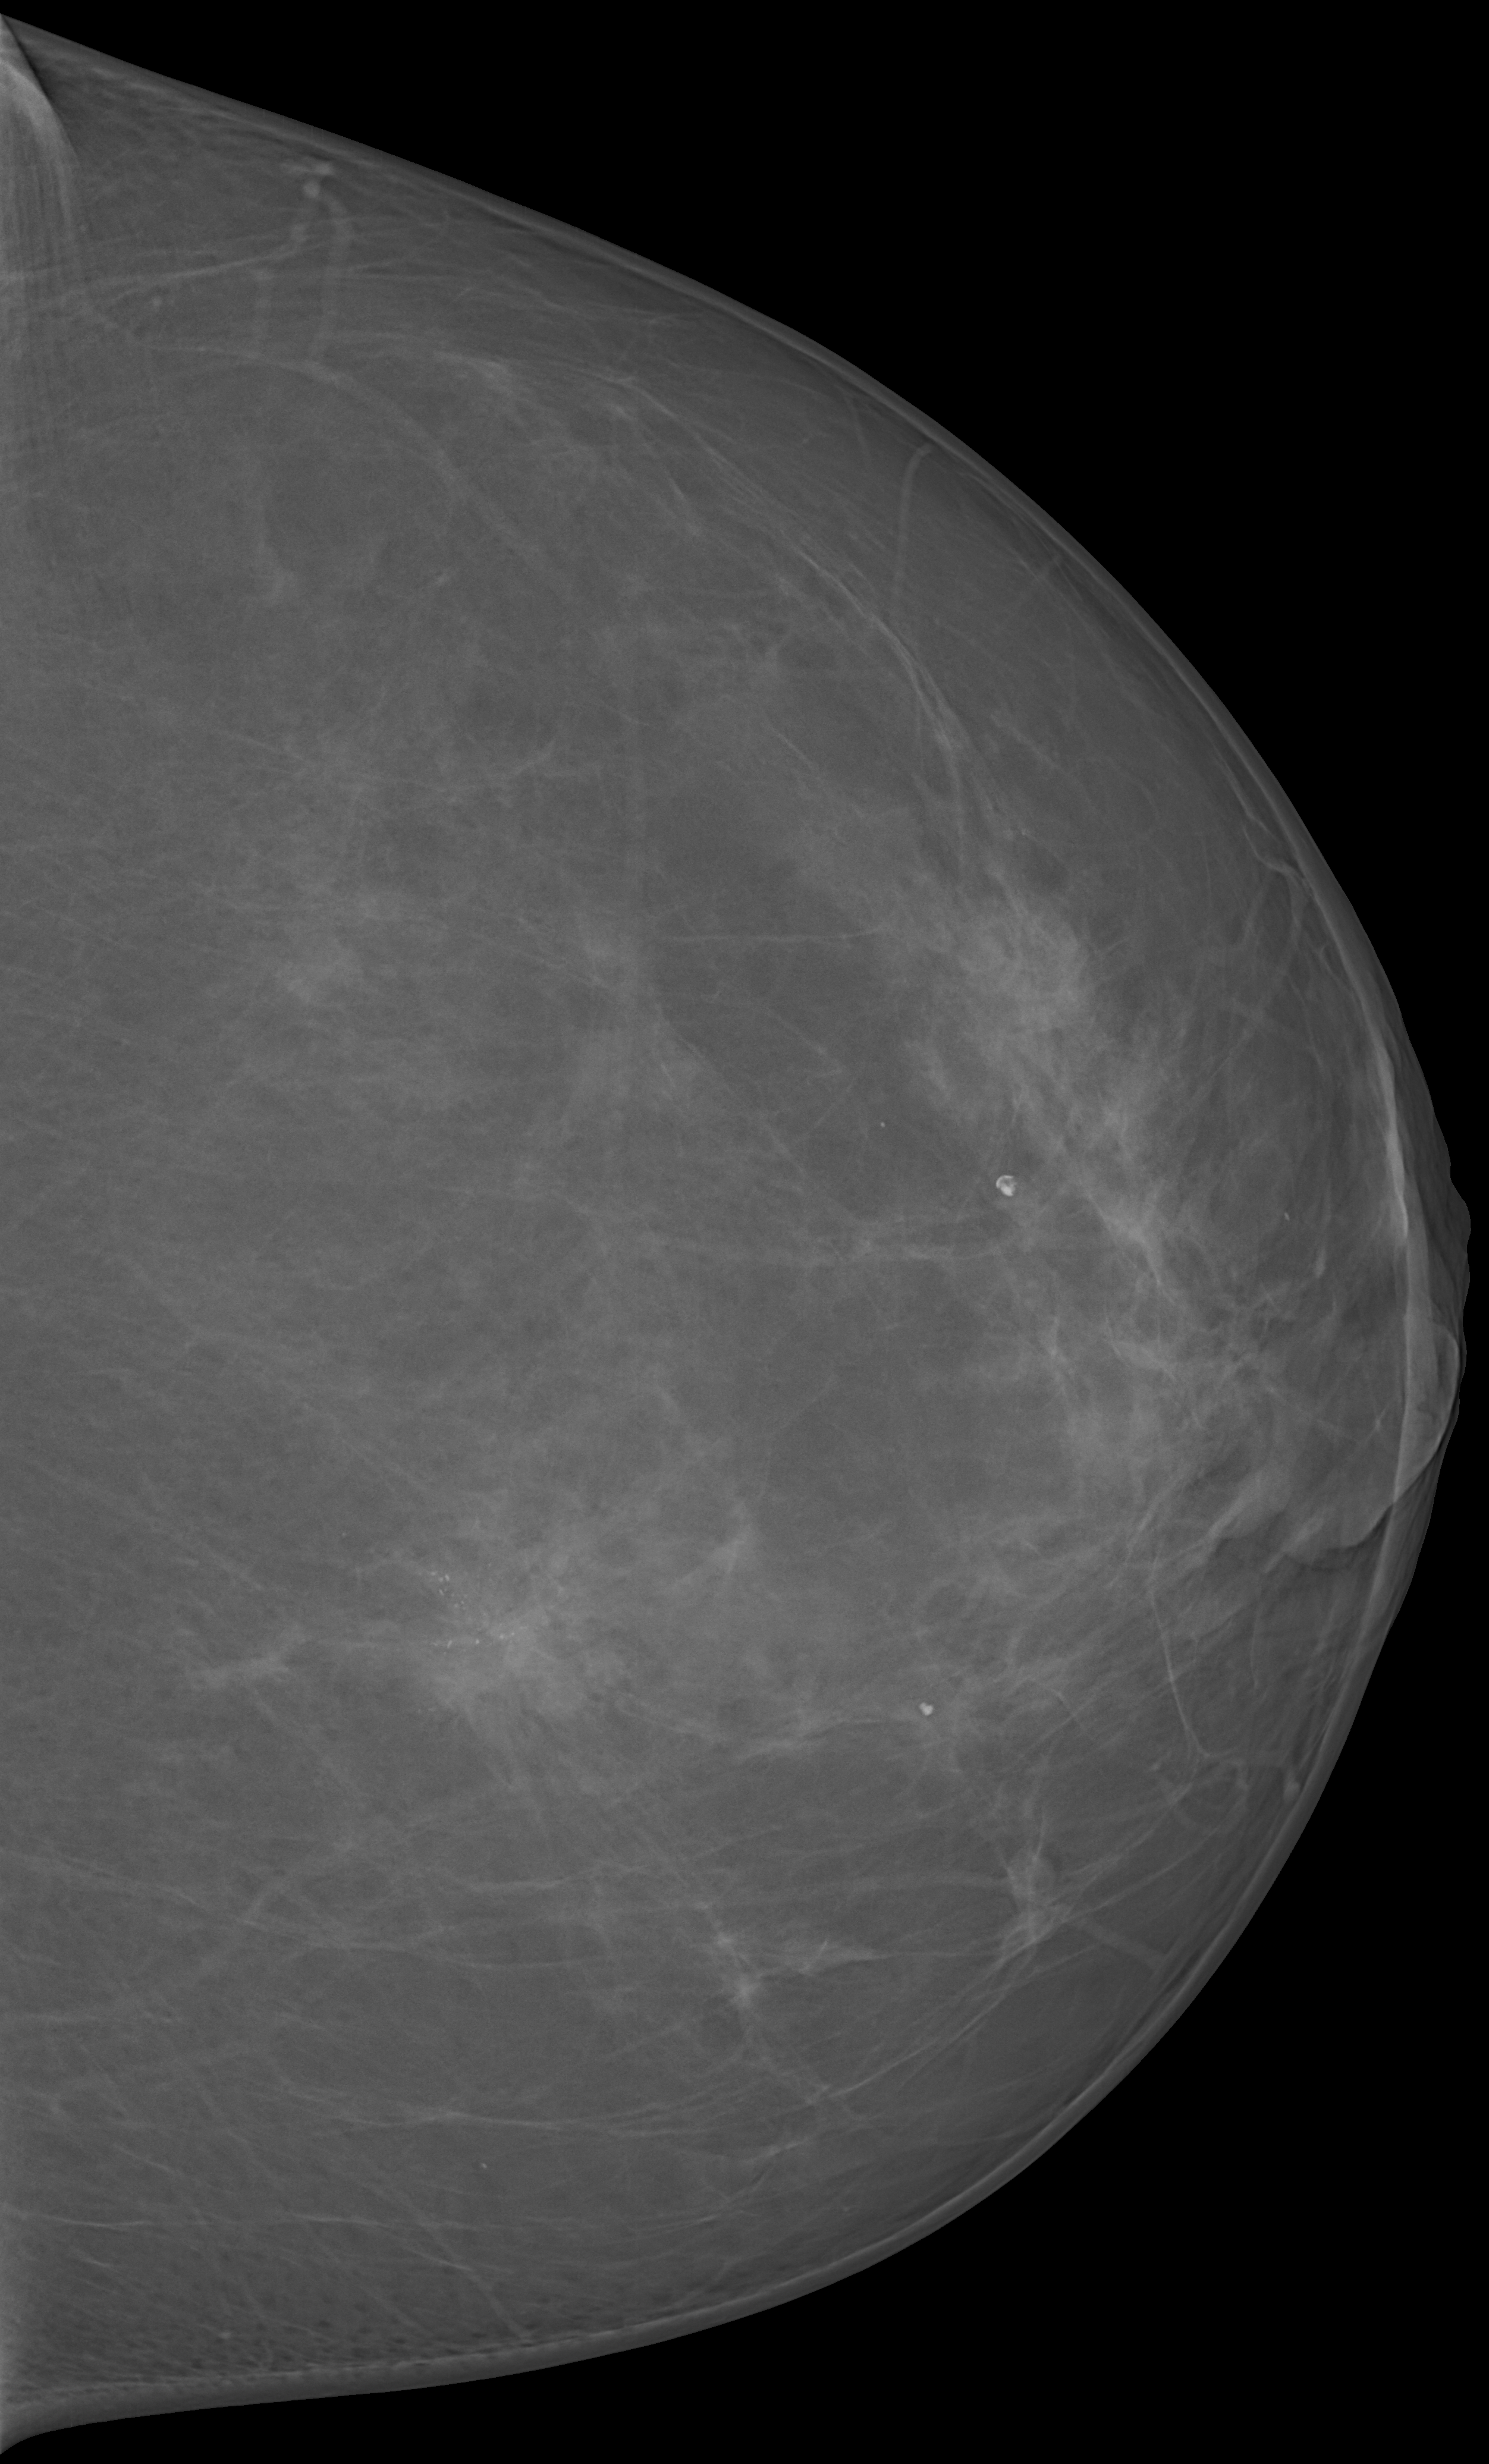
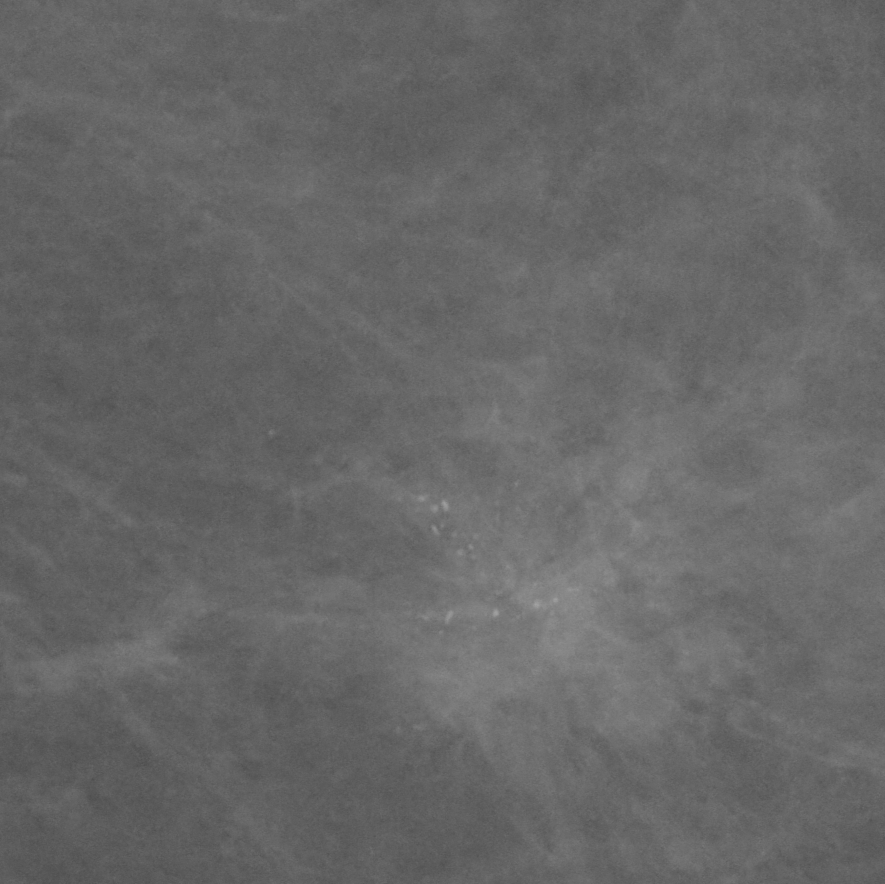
Mammogram of the left breast, CC view.
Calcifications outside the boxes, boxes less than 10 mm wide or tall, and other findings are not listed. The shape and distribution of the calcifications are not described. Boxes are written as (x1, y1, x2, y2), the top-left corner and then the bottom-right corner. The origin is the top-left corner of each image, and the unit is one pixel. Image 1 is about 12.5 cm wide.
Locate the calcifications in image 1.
Marked in image 1: calcifications, at (404, 1560, 591, 1740).
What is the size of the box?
The box measures about 16 x 15 mm (width x height).
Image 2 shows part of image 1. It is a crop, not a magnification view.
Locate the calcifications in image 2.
In image 2, one box marks calcifications, at (372, 476, 687, 778).